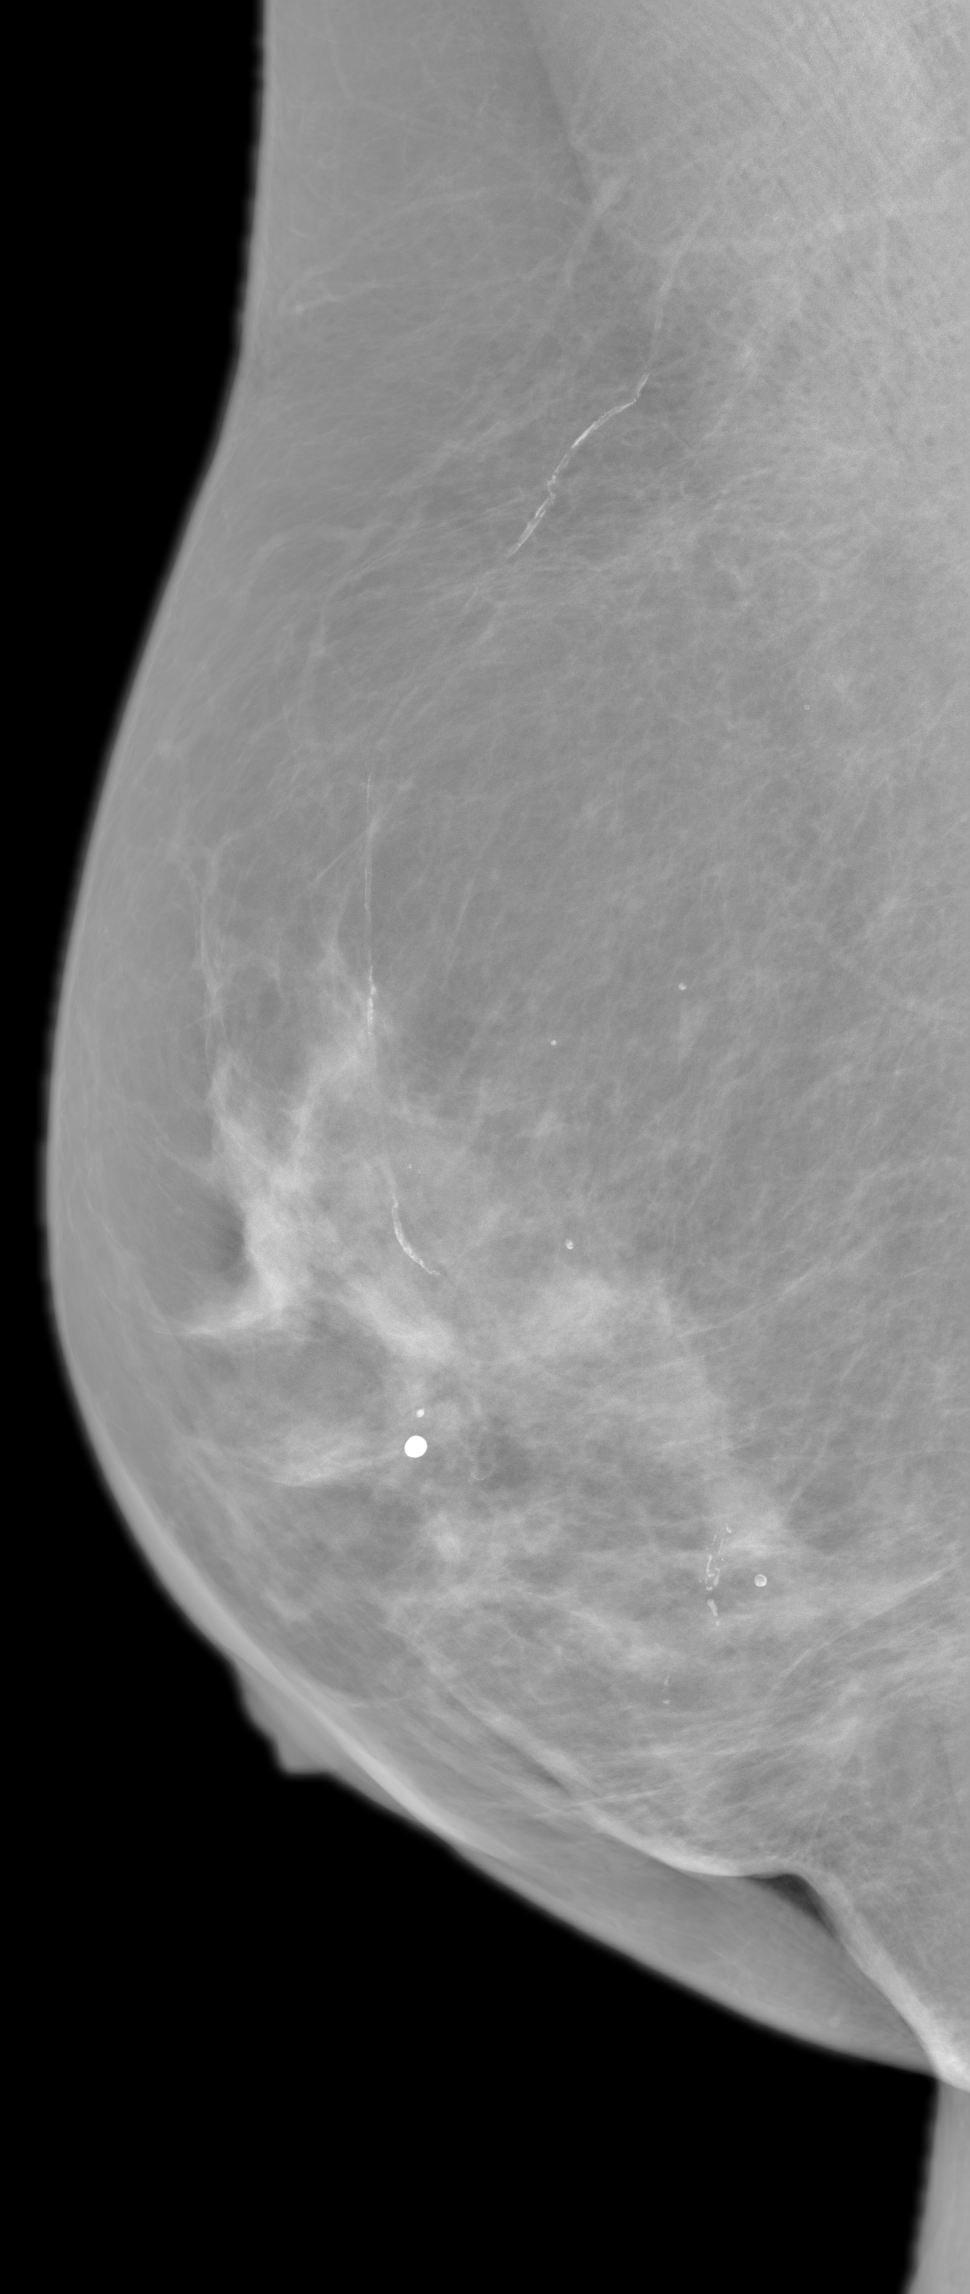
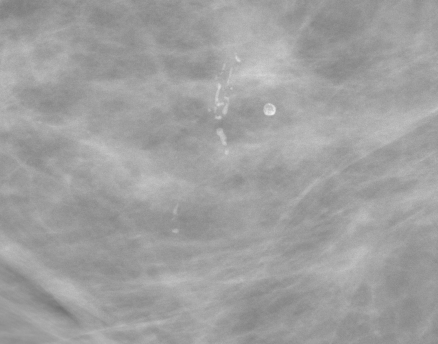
Mediolateral oblique (MLO) view, right breast, digital mammogram.
Acquired on a GE unit.
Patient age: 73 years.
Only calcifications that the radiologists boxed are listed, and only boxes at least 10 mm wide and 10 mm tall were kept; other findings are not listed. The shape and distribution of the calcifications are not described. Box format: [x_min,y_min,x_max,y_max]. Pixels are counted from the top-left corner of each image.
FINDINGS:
Microcalcifications are marked in image 1 (one box): [667,1493,775,1649].
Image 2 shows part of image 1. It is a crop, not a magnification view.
In image 2, the box around the marked calcifications lies at [176,22,284,178].